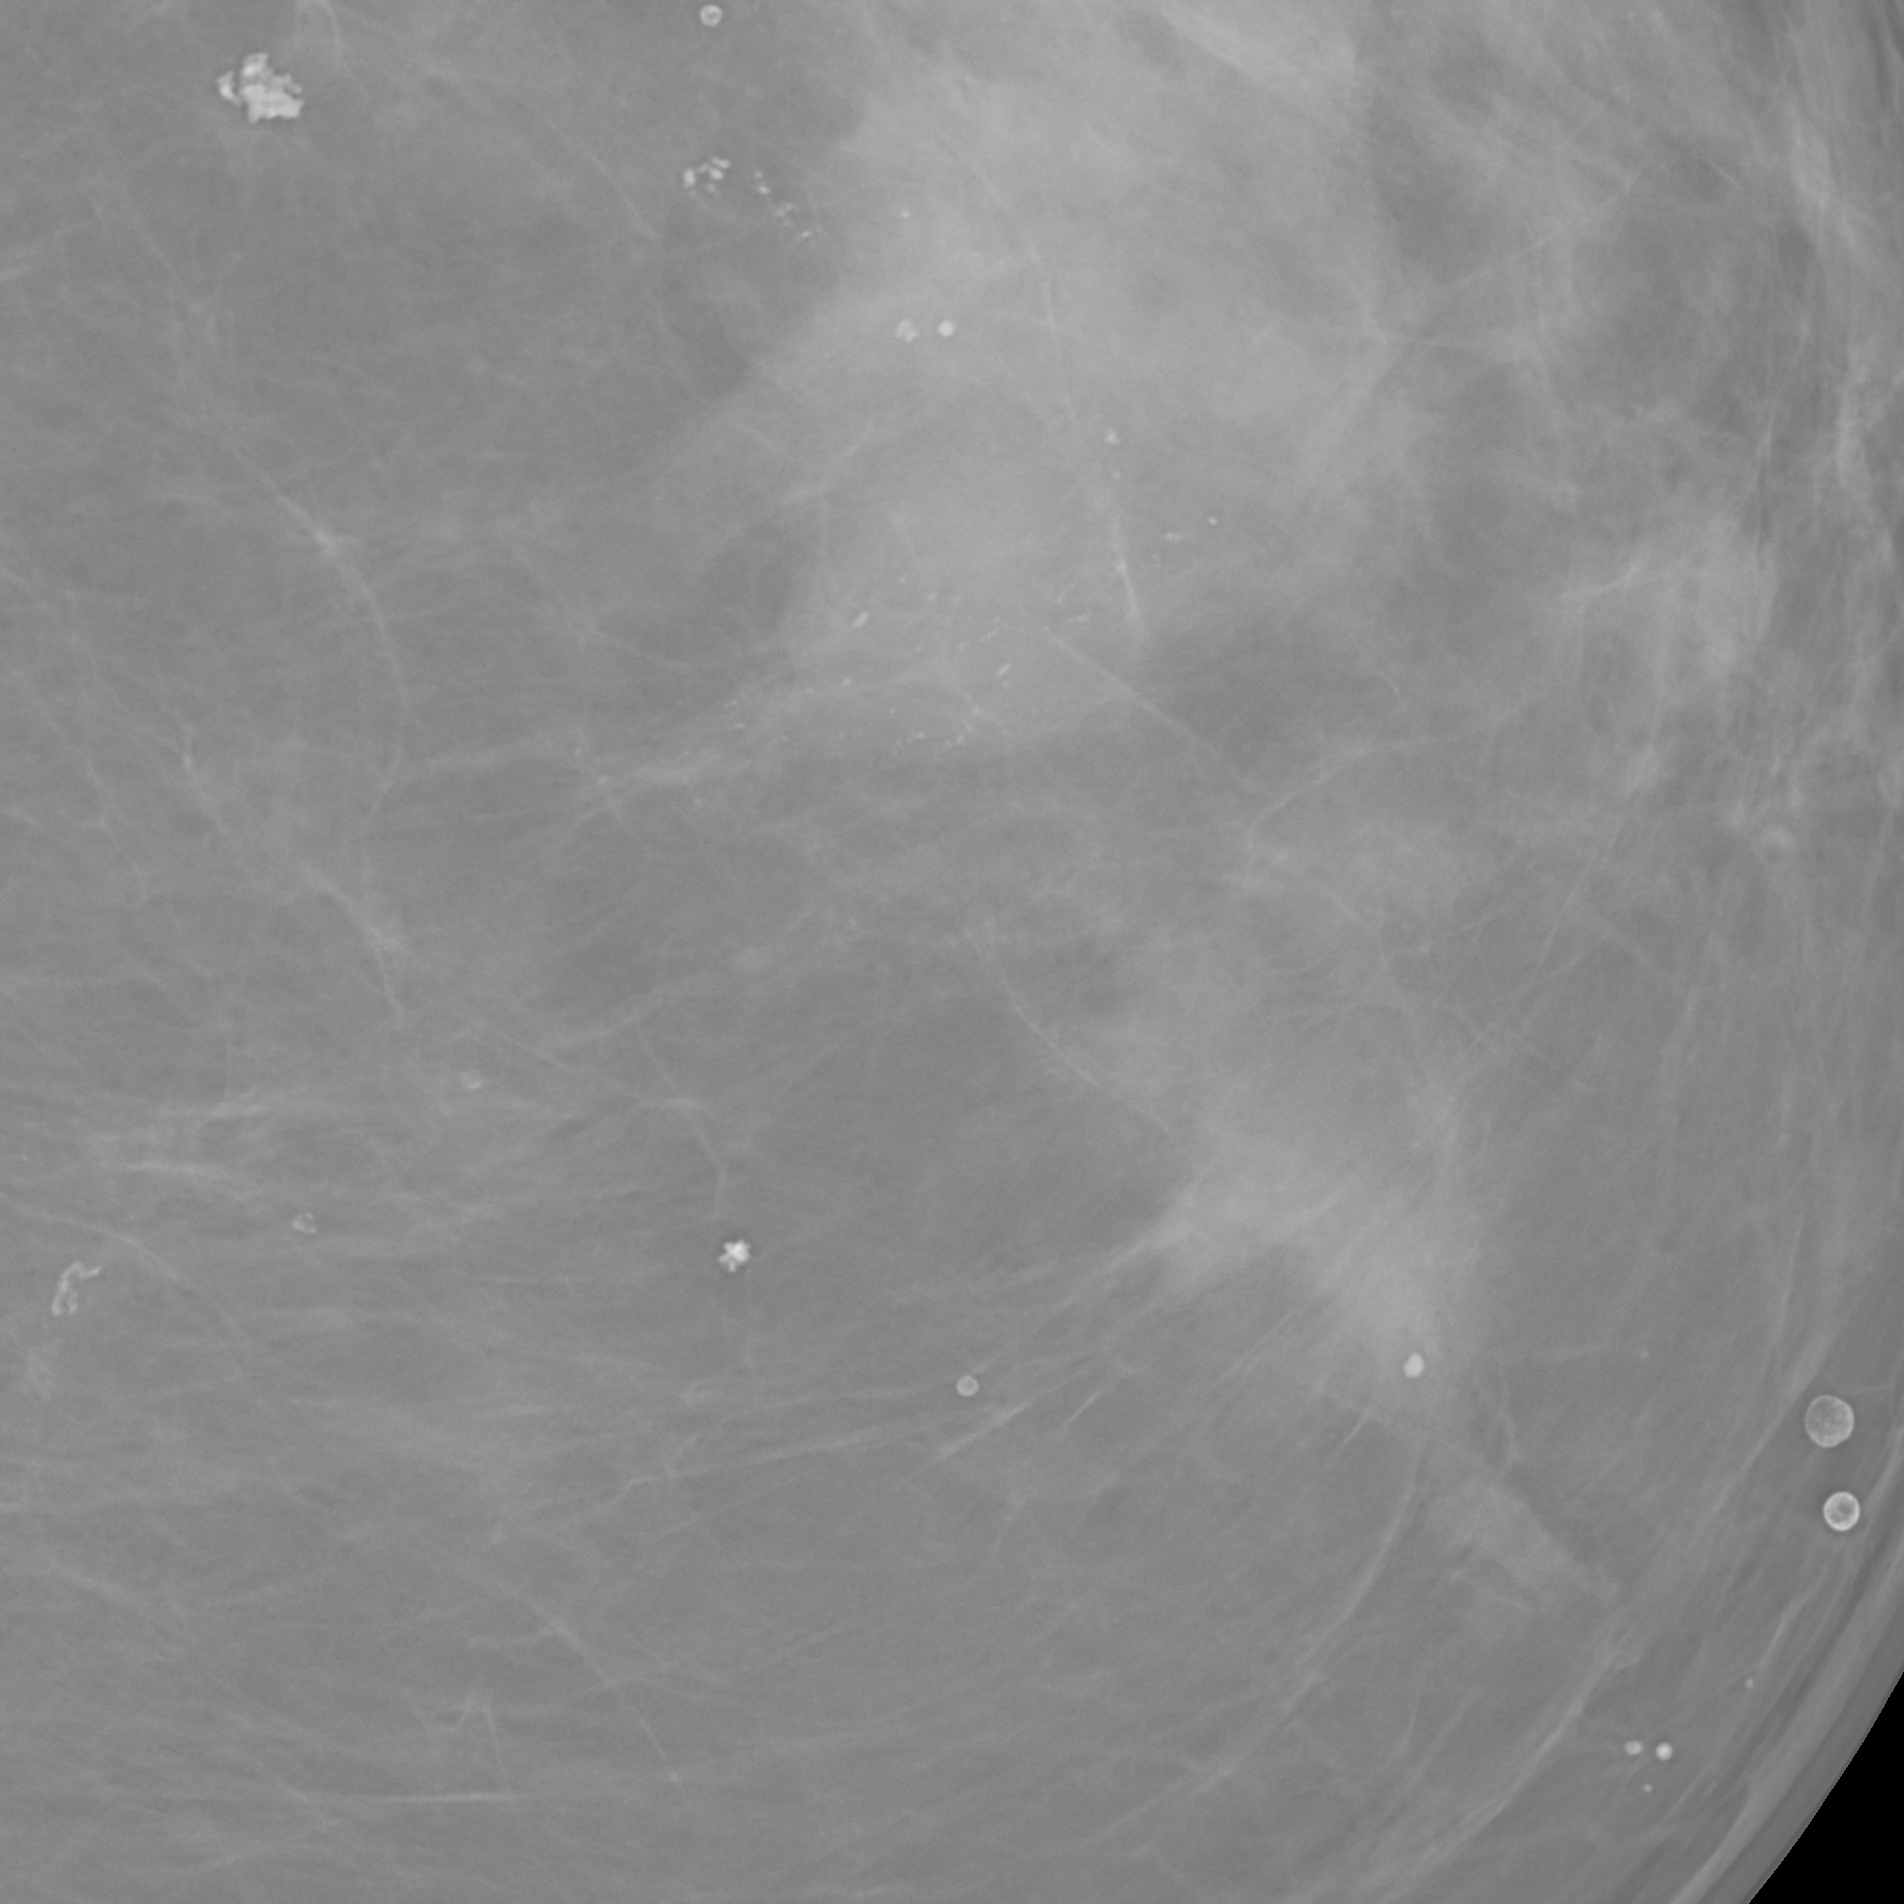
Part of a mammogram, cropped from the full view.
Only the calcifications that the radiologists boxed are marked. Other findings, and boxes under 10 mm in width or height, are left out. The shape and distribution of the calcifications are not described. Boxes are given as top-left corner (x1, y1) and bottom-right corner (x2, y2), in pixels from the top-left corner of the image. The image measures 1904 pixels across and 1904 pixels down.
{"finding": "microcalcifications", "boxes": [{"x1": 559, "y1": 506, "x2": 1246, "y2": 849}]}